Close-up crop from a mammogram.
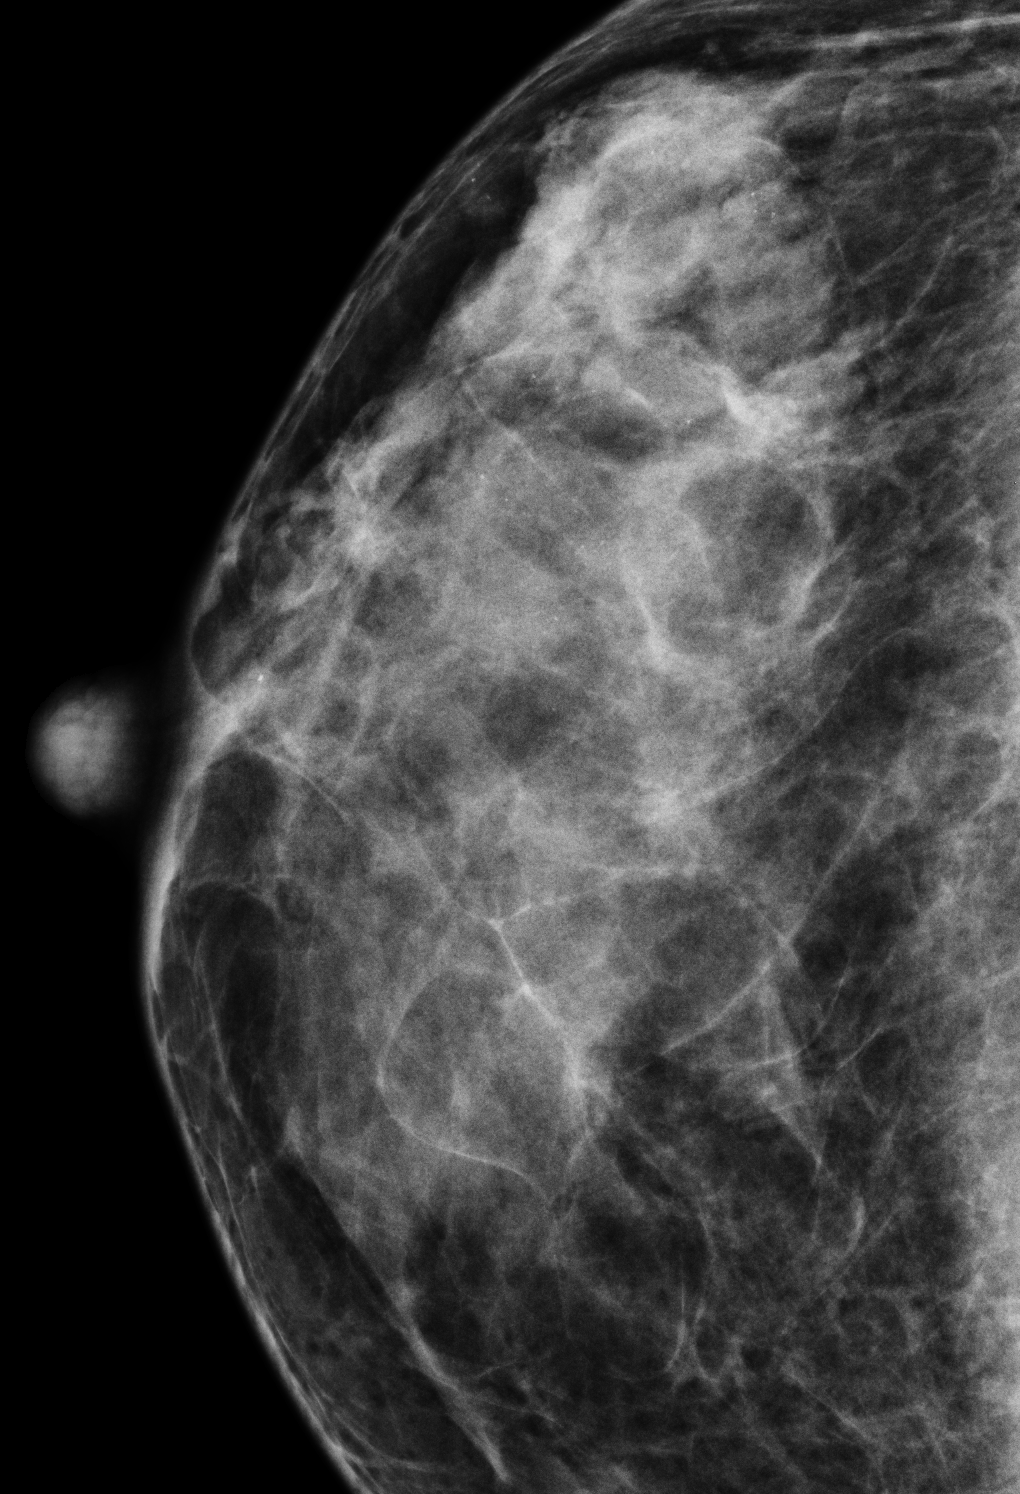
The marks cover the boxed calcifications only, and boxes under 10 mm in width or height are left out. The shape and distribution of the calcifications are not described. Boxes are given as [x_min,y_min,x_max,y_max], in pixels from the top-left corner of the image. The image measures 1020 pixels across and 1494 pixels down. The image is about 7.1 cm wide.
In the image, one box marks calcifications, at [539,91,810,421].
The box measures about 19 x 23 mm (width x height).